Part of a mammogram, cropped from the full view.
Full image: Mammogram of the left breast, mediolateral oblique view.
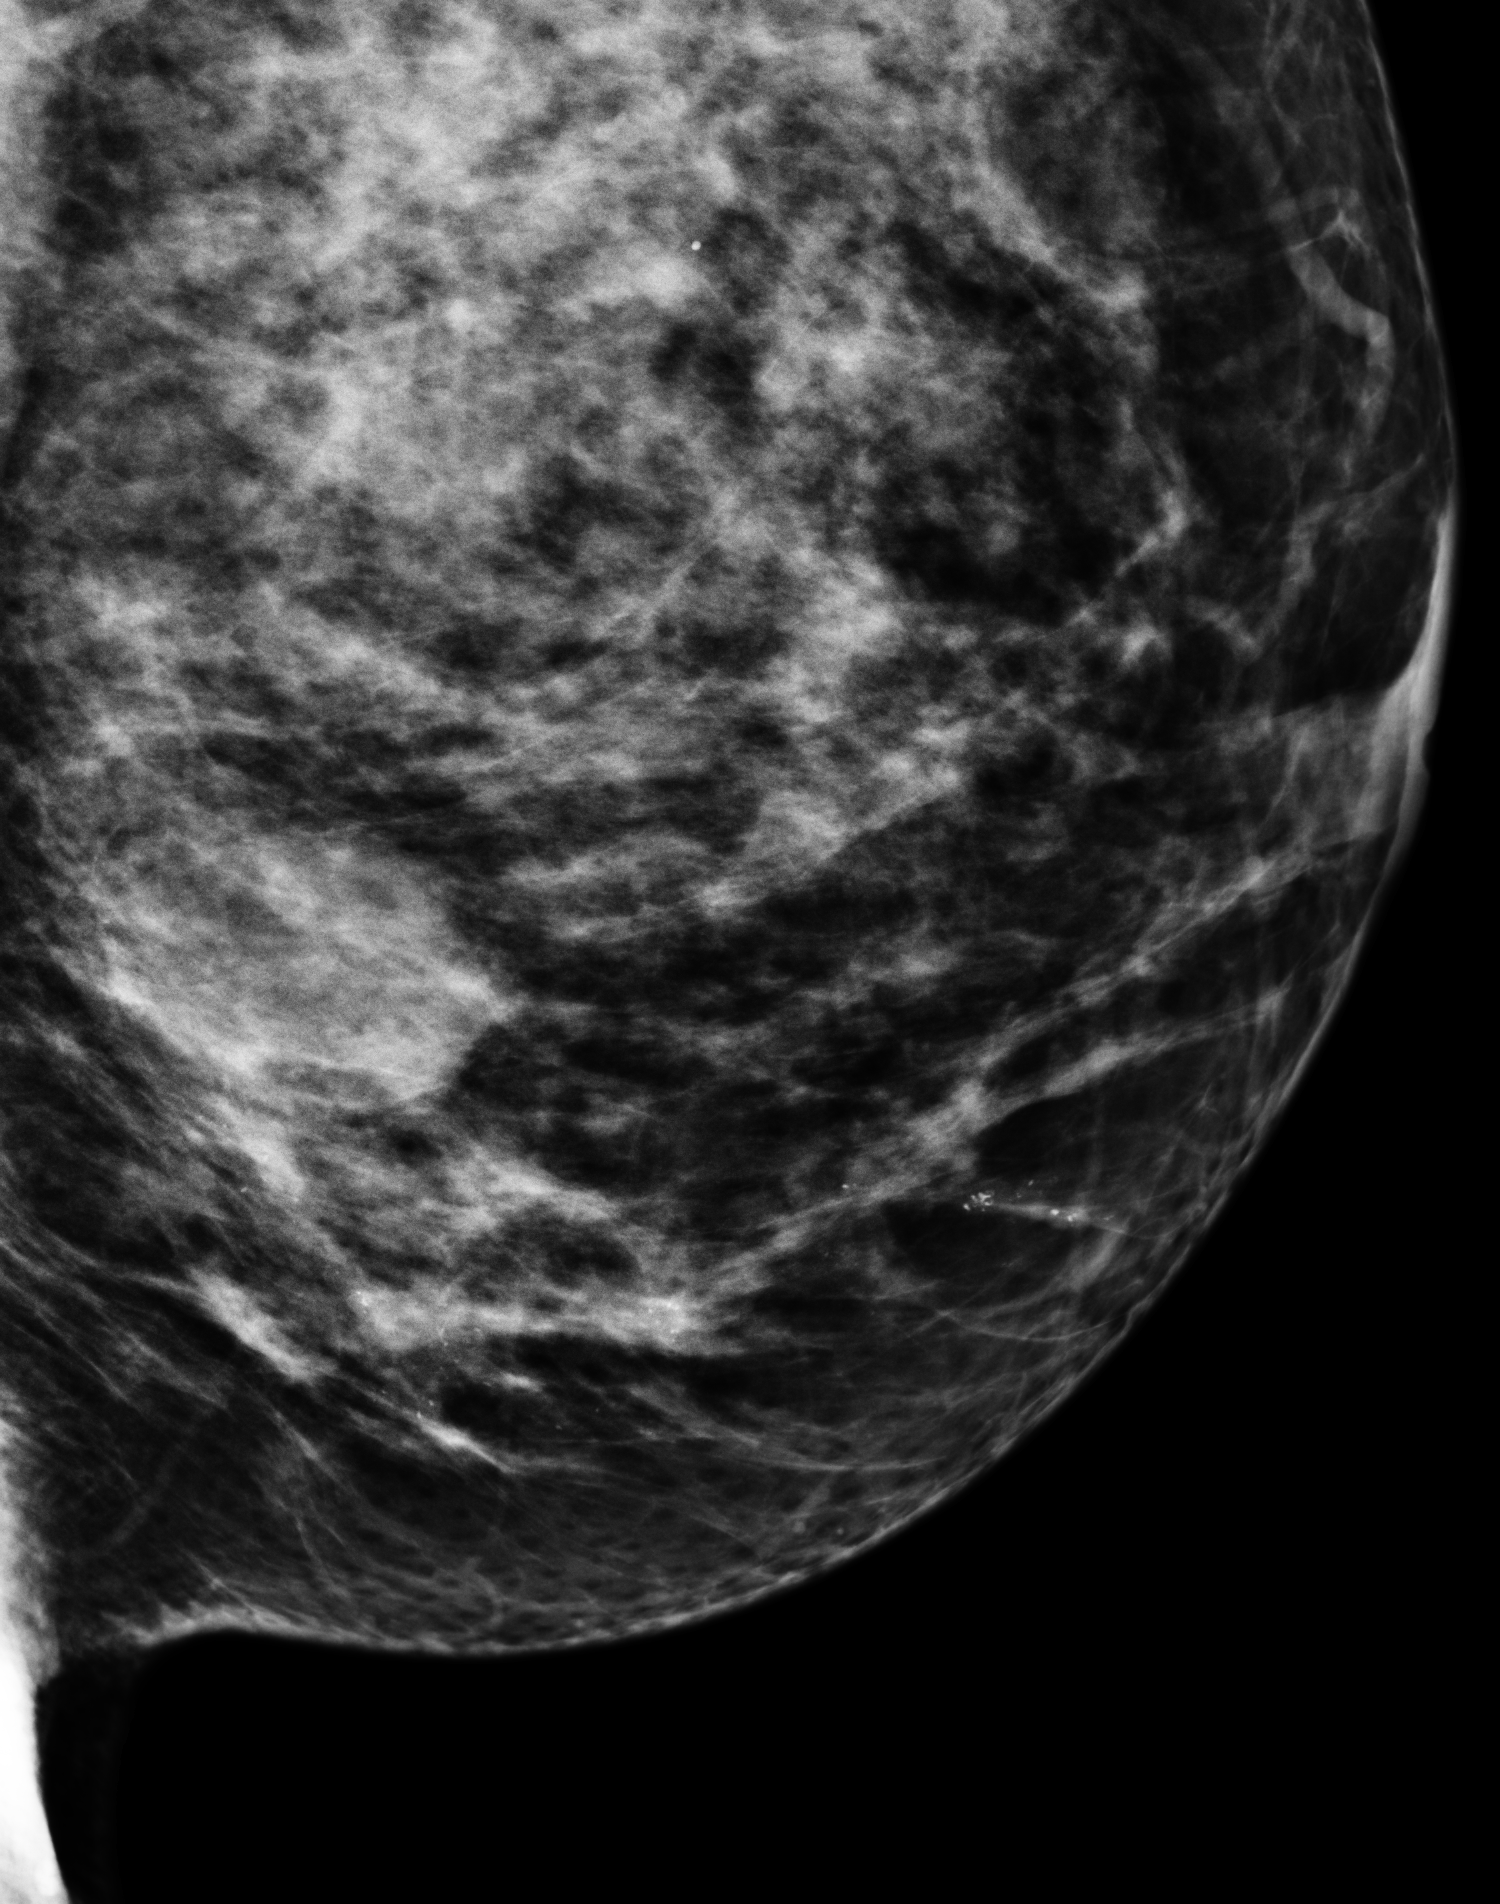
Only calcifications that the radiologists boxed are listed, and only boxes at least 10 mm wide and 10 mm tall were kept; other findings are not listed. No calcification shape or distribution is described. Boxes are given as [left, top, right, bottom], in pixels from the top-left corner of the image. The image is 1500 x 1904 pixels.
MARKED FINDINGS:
Microcalcifications are marked (one box): [212, 1126, 1193, 1432].